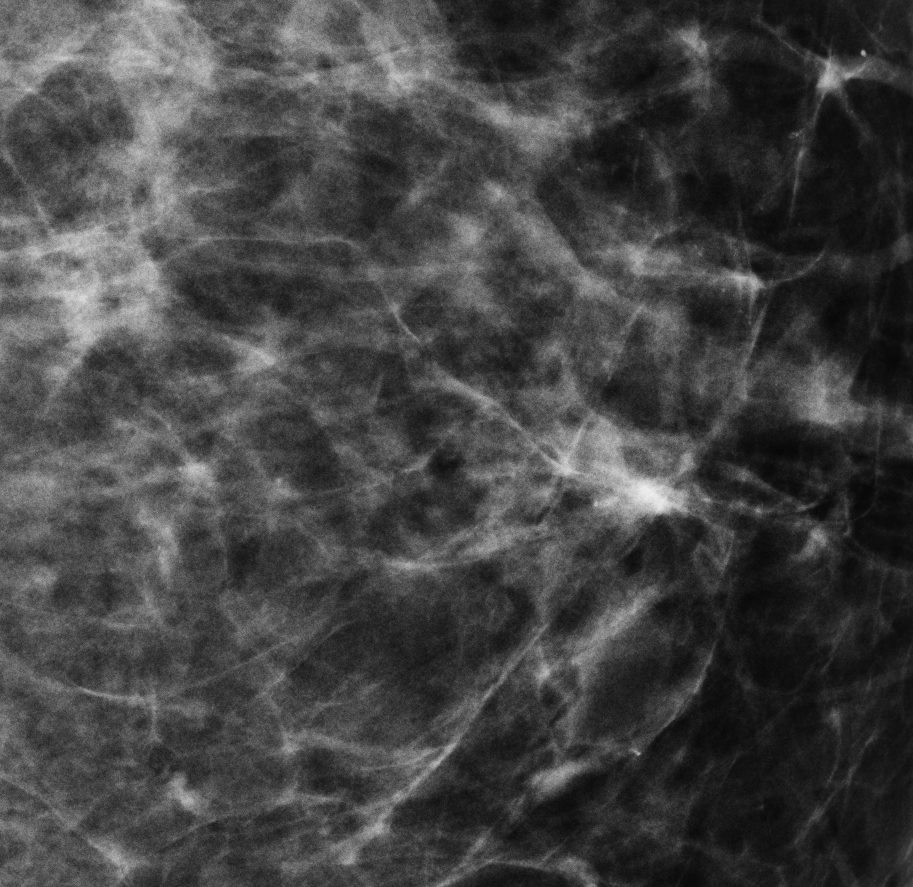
This image is cropped from a mammogram.
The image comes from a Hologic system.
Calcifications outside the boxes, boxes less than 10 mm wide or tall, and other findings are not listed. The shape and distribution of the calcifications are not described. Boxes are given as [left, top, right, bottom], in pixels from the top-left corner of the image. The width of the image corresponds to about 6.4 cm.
Marked: calcifications, at [638, 172, 853, 415].
The box measures about 15 x 17 mm (width x height).